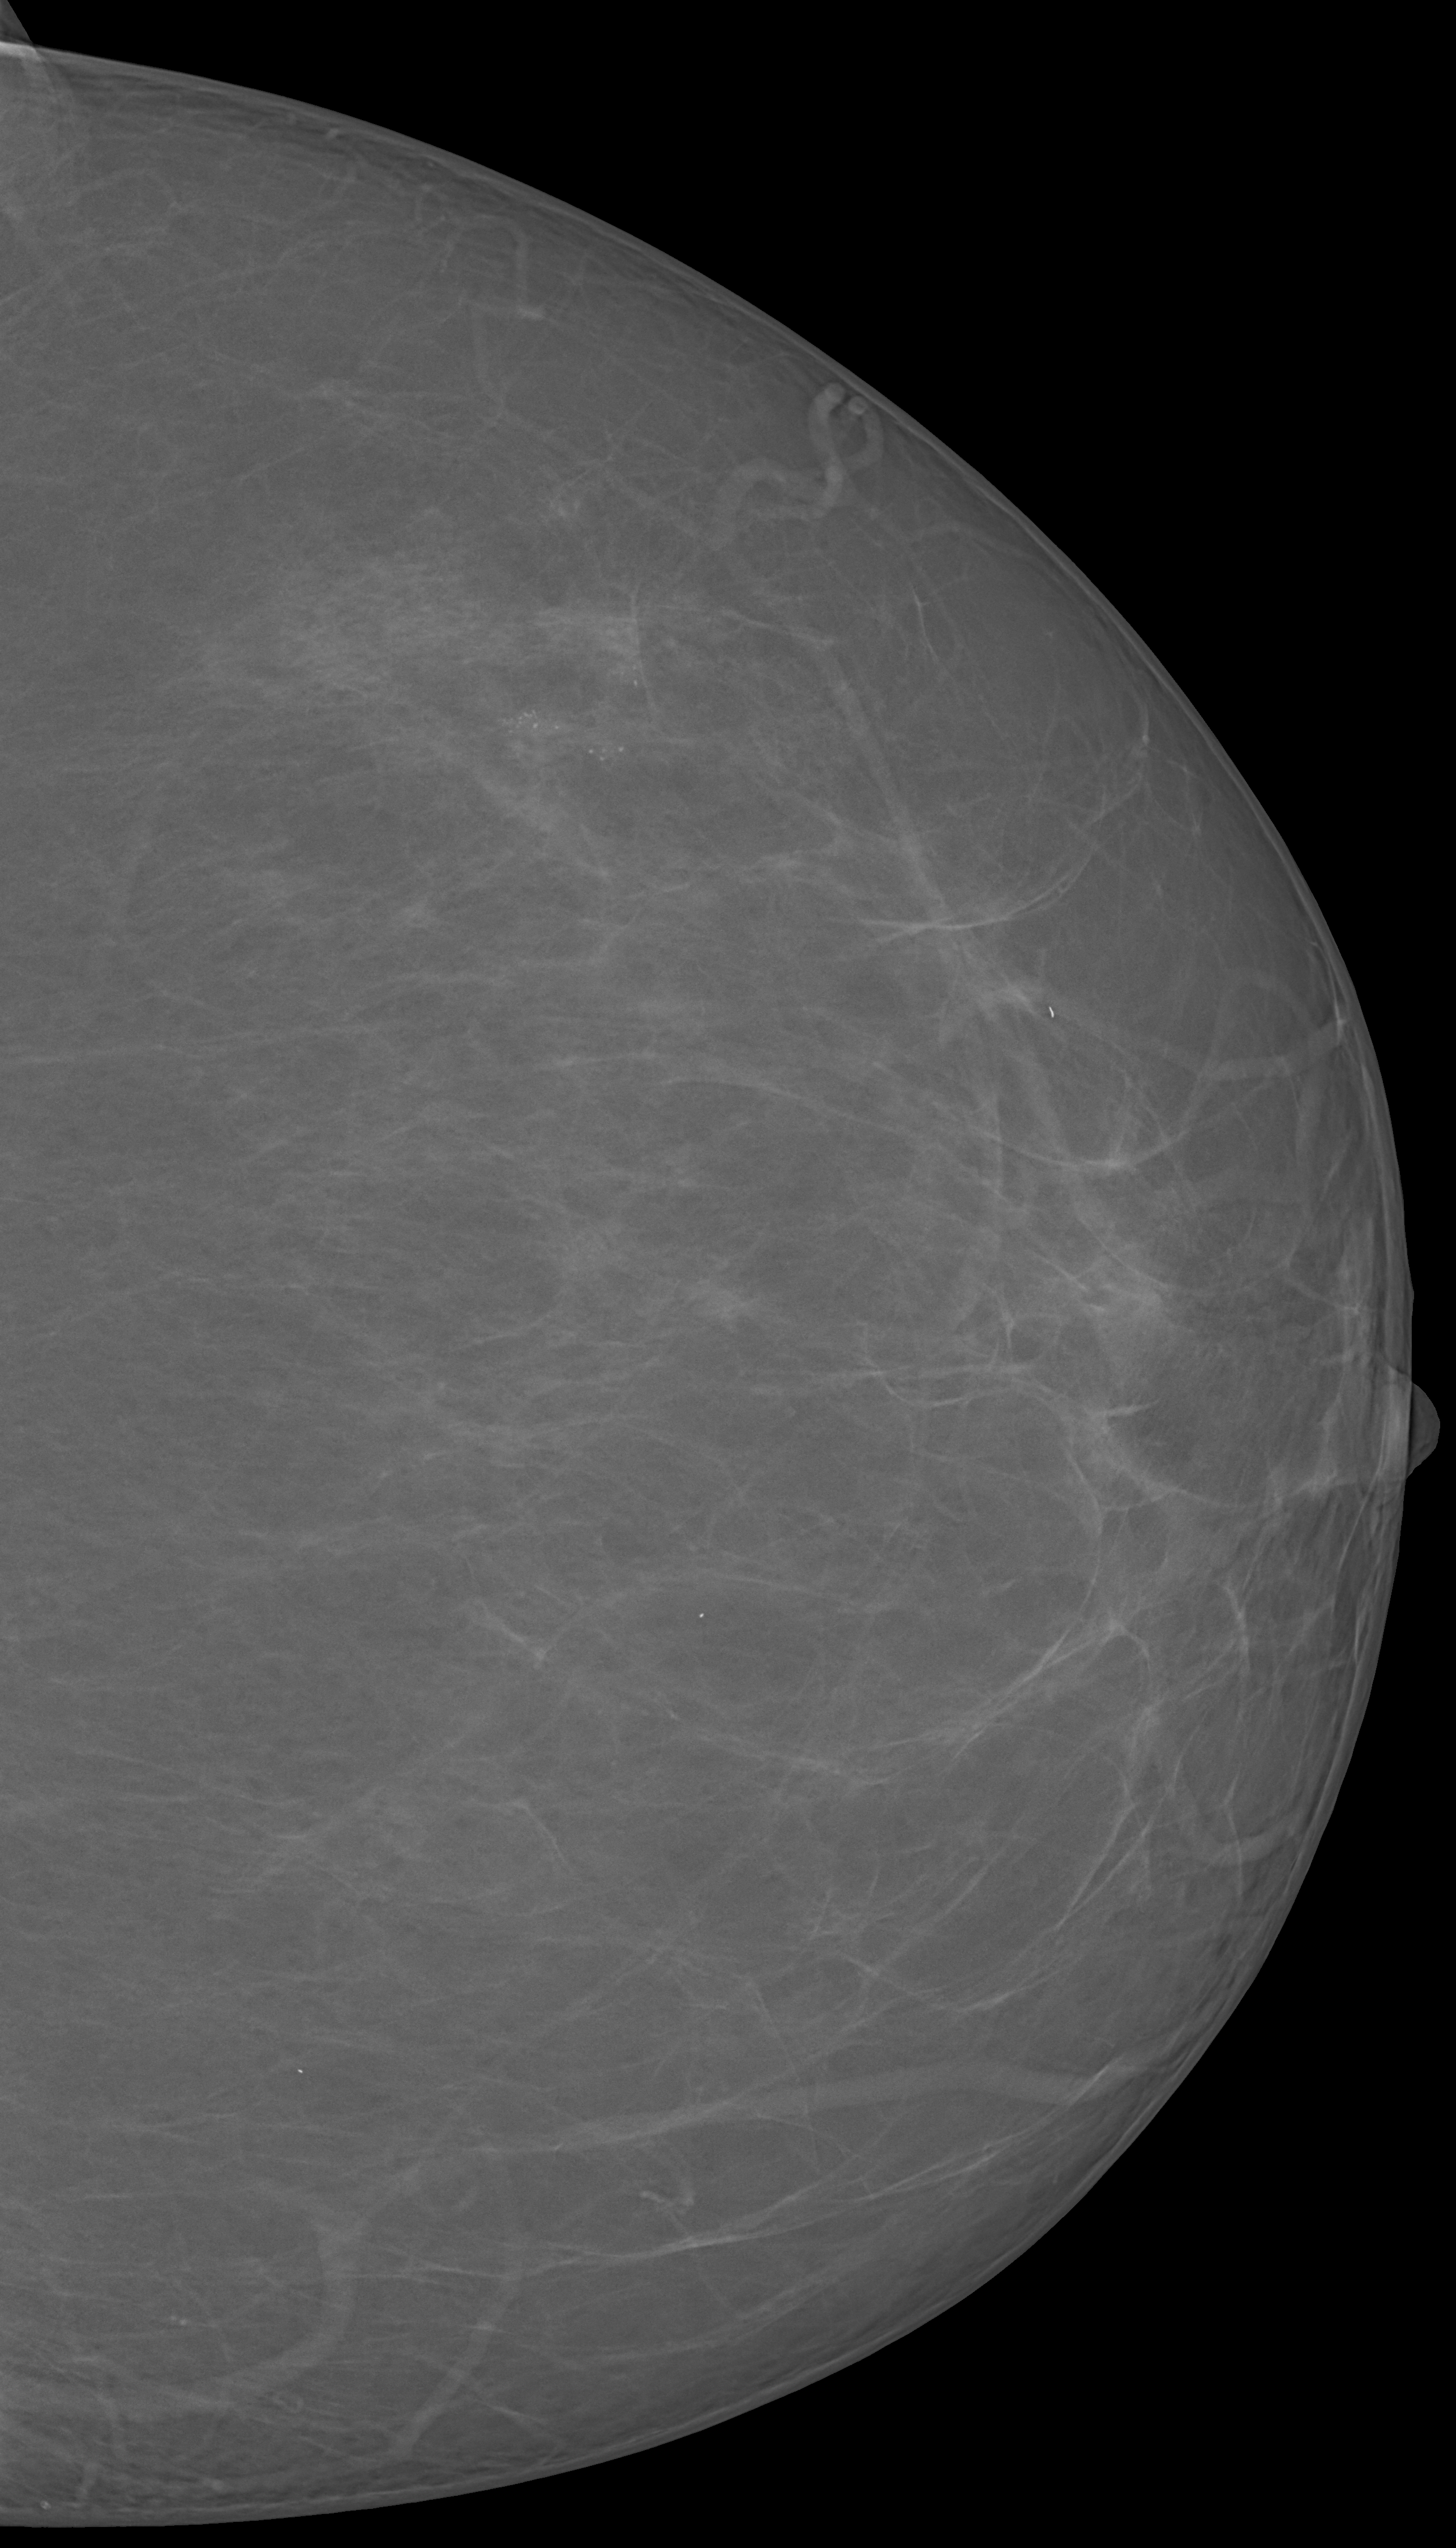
This is the craniocaudal (CC) view of the left breast.
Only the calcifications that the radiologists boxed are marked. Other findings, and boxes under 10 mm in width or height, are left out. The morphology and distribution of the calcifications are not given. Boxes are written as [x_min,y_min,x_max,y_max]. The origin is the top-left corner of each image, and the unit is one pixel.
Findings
In image 1, one box marks calcifications, at [479,659,663,790].
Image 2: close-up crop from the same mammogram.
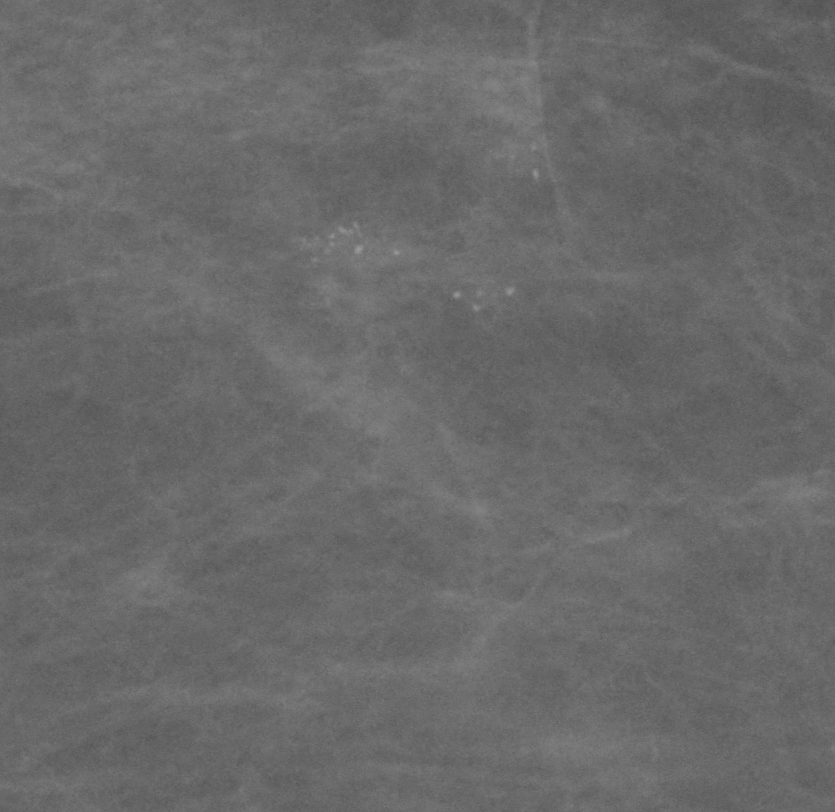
The marked calcifications lie within [260,131,584,363] in image 2.